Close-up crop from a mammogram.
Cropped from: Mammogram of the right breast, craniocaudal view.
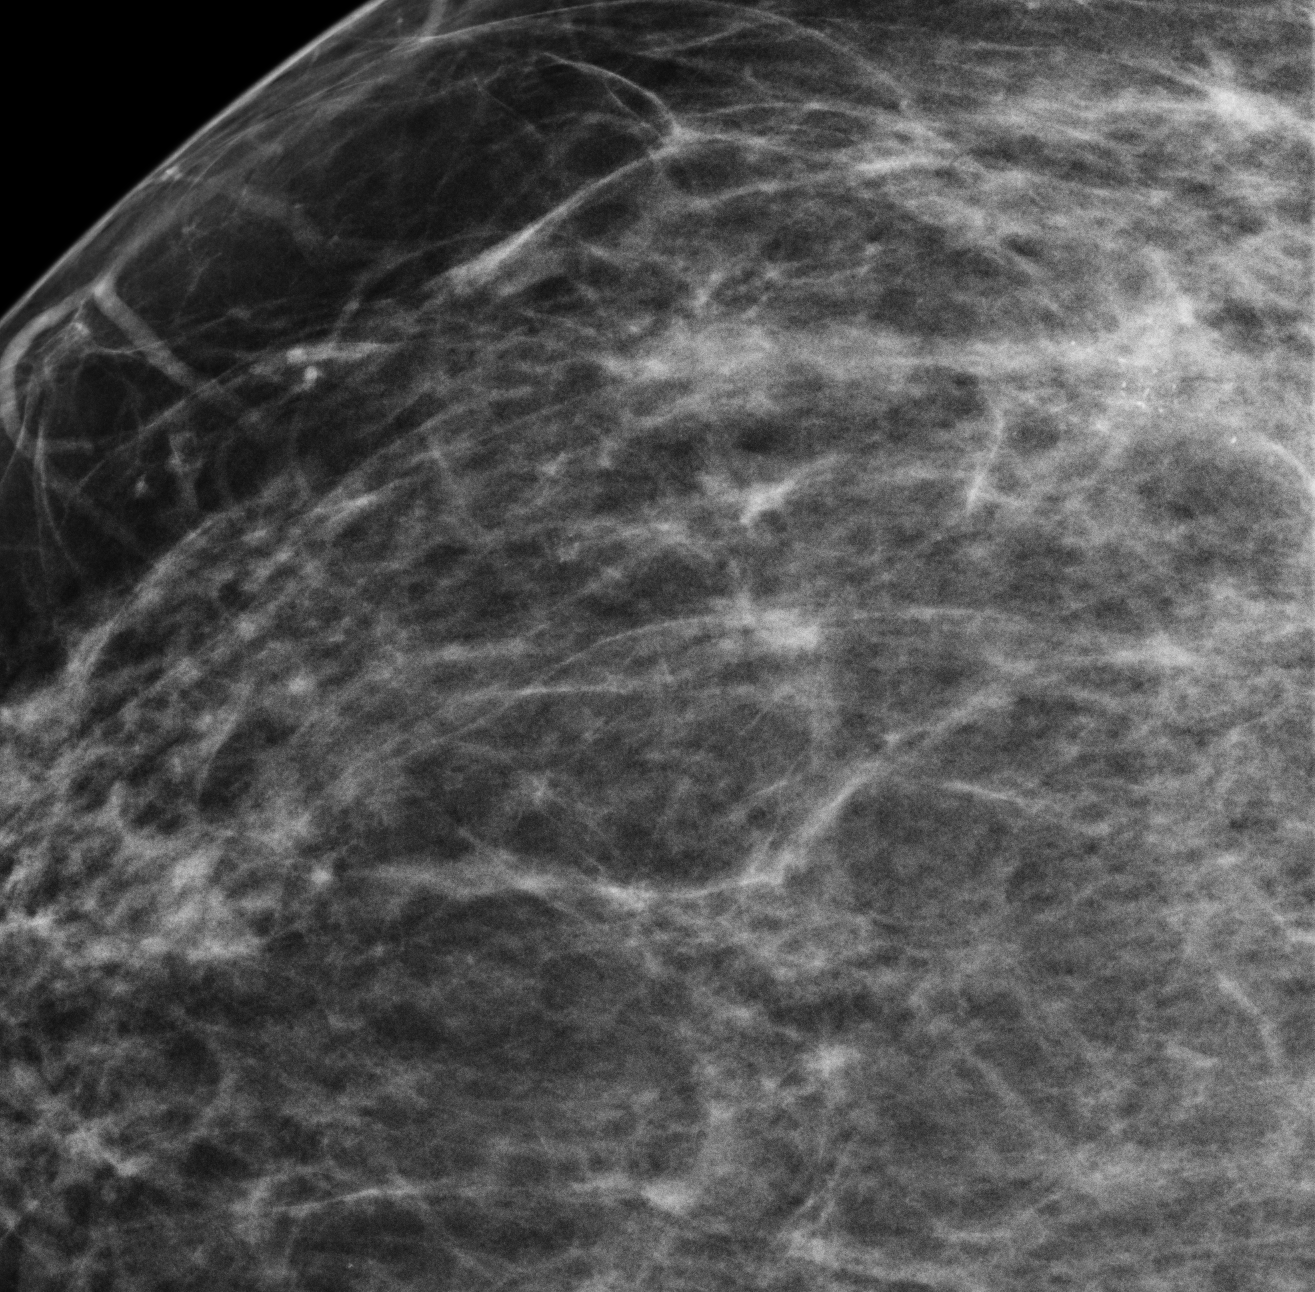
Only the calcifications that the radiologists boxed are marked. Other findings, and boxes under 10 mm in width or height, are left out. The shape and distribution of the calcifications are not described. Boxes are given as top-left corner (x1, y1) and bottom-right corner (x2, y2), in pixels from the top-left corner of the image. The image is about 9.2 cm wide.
Microcalcifications are marked (one box): {"x1": 990, "y1": 284, "x2": 1298, "y2": 505}.
The box measures about 22 x 15 mm (width x height).